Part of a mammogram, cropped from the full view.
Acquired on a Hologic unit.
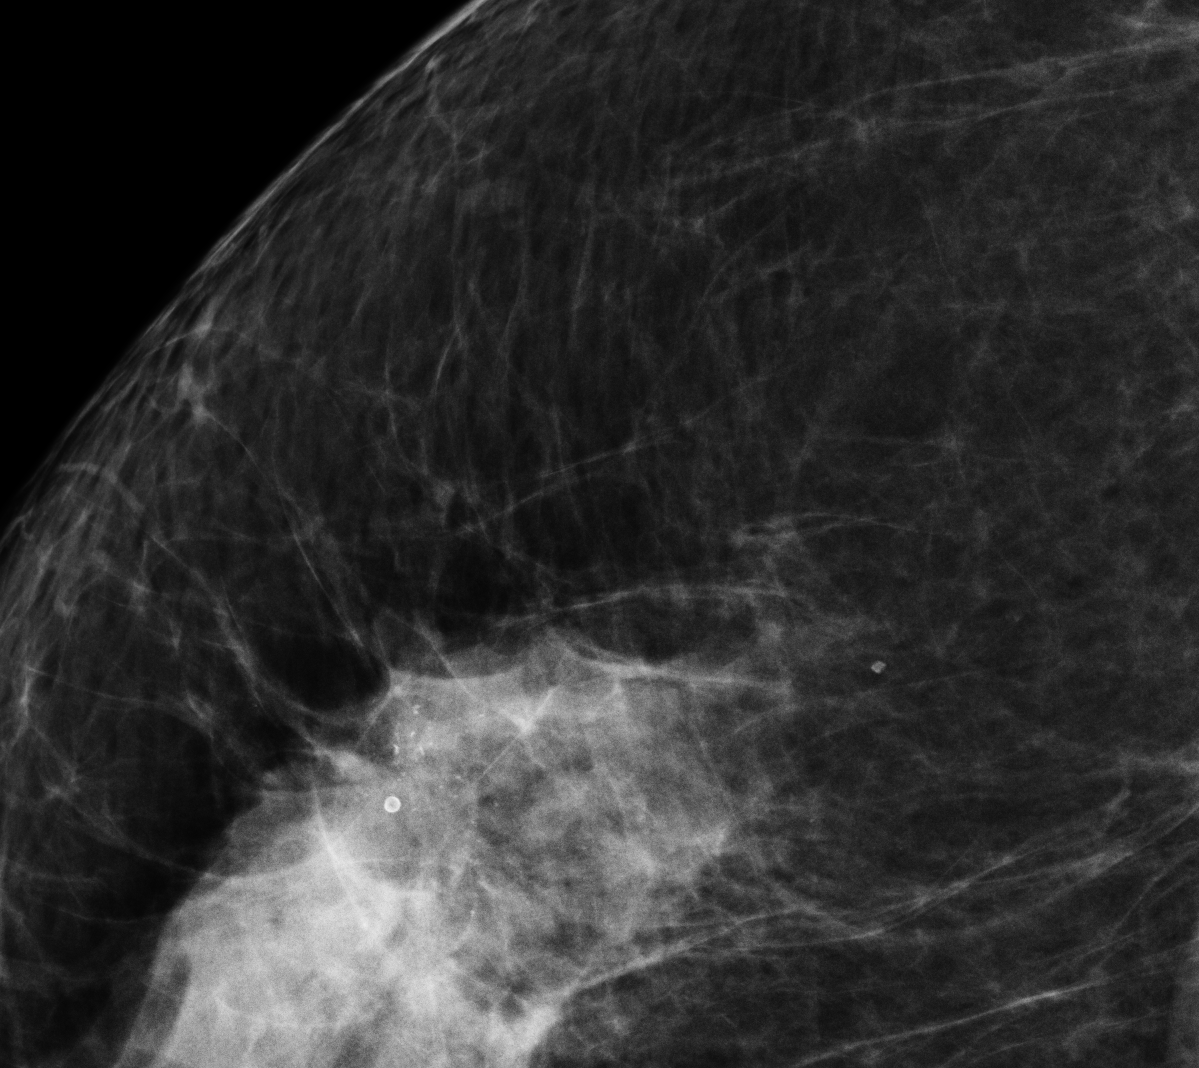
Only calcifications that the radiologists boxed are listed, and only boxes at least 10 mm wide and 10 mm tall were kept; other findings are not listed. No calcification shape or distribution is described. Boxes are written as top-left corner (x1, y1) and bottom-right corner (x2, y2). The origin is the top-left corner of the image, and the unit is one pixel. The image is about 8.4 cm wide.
The radiologists marked microcalcifications: {"x1": 336, "y1": 666, "x2": 492, "y2": 954}.
The box measures about 11 x 20 mm (width x height).